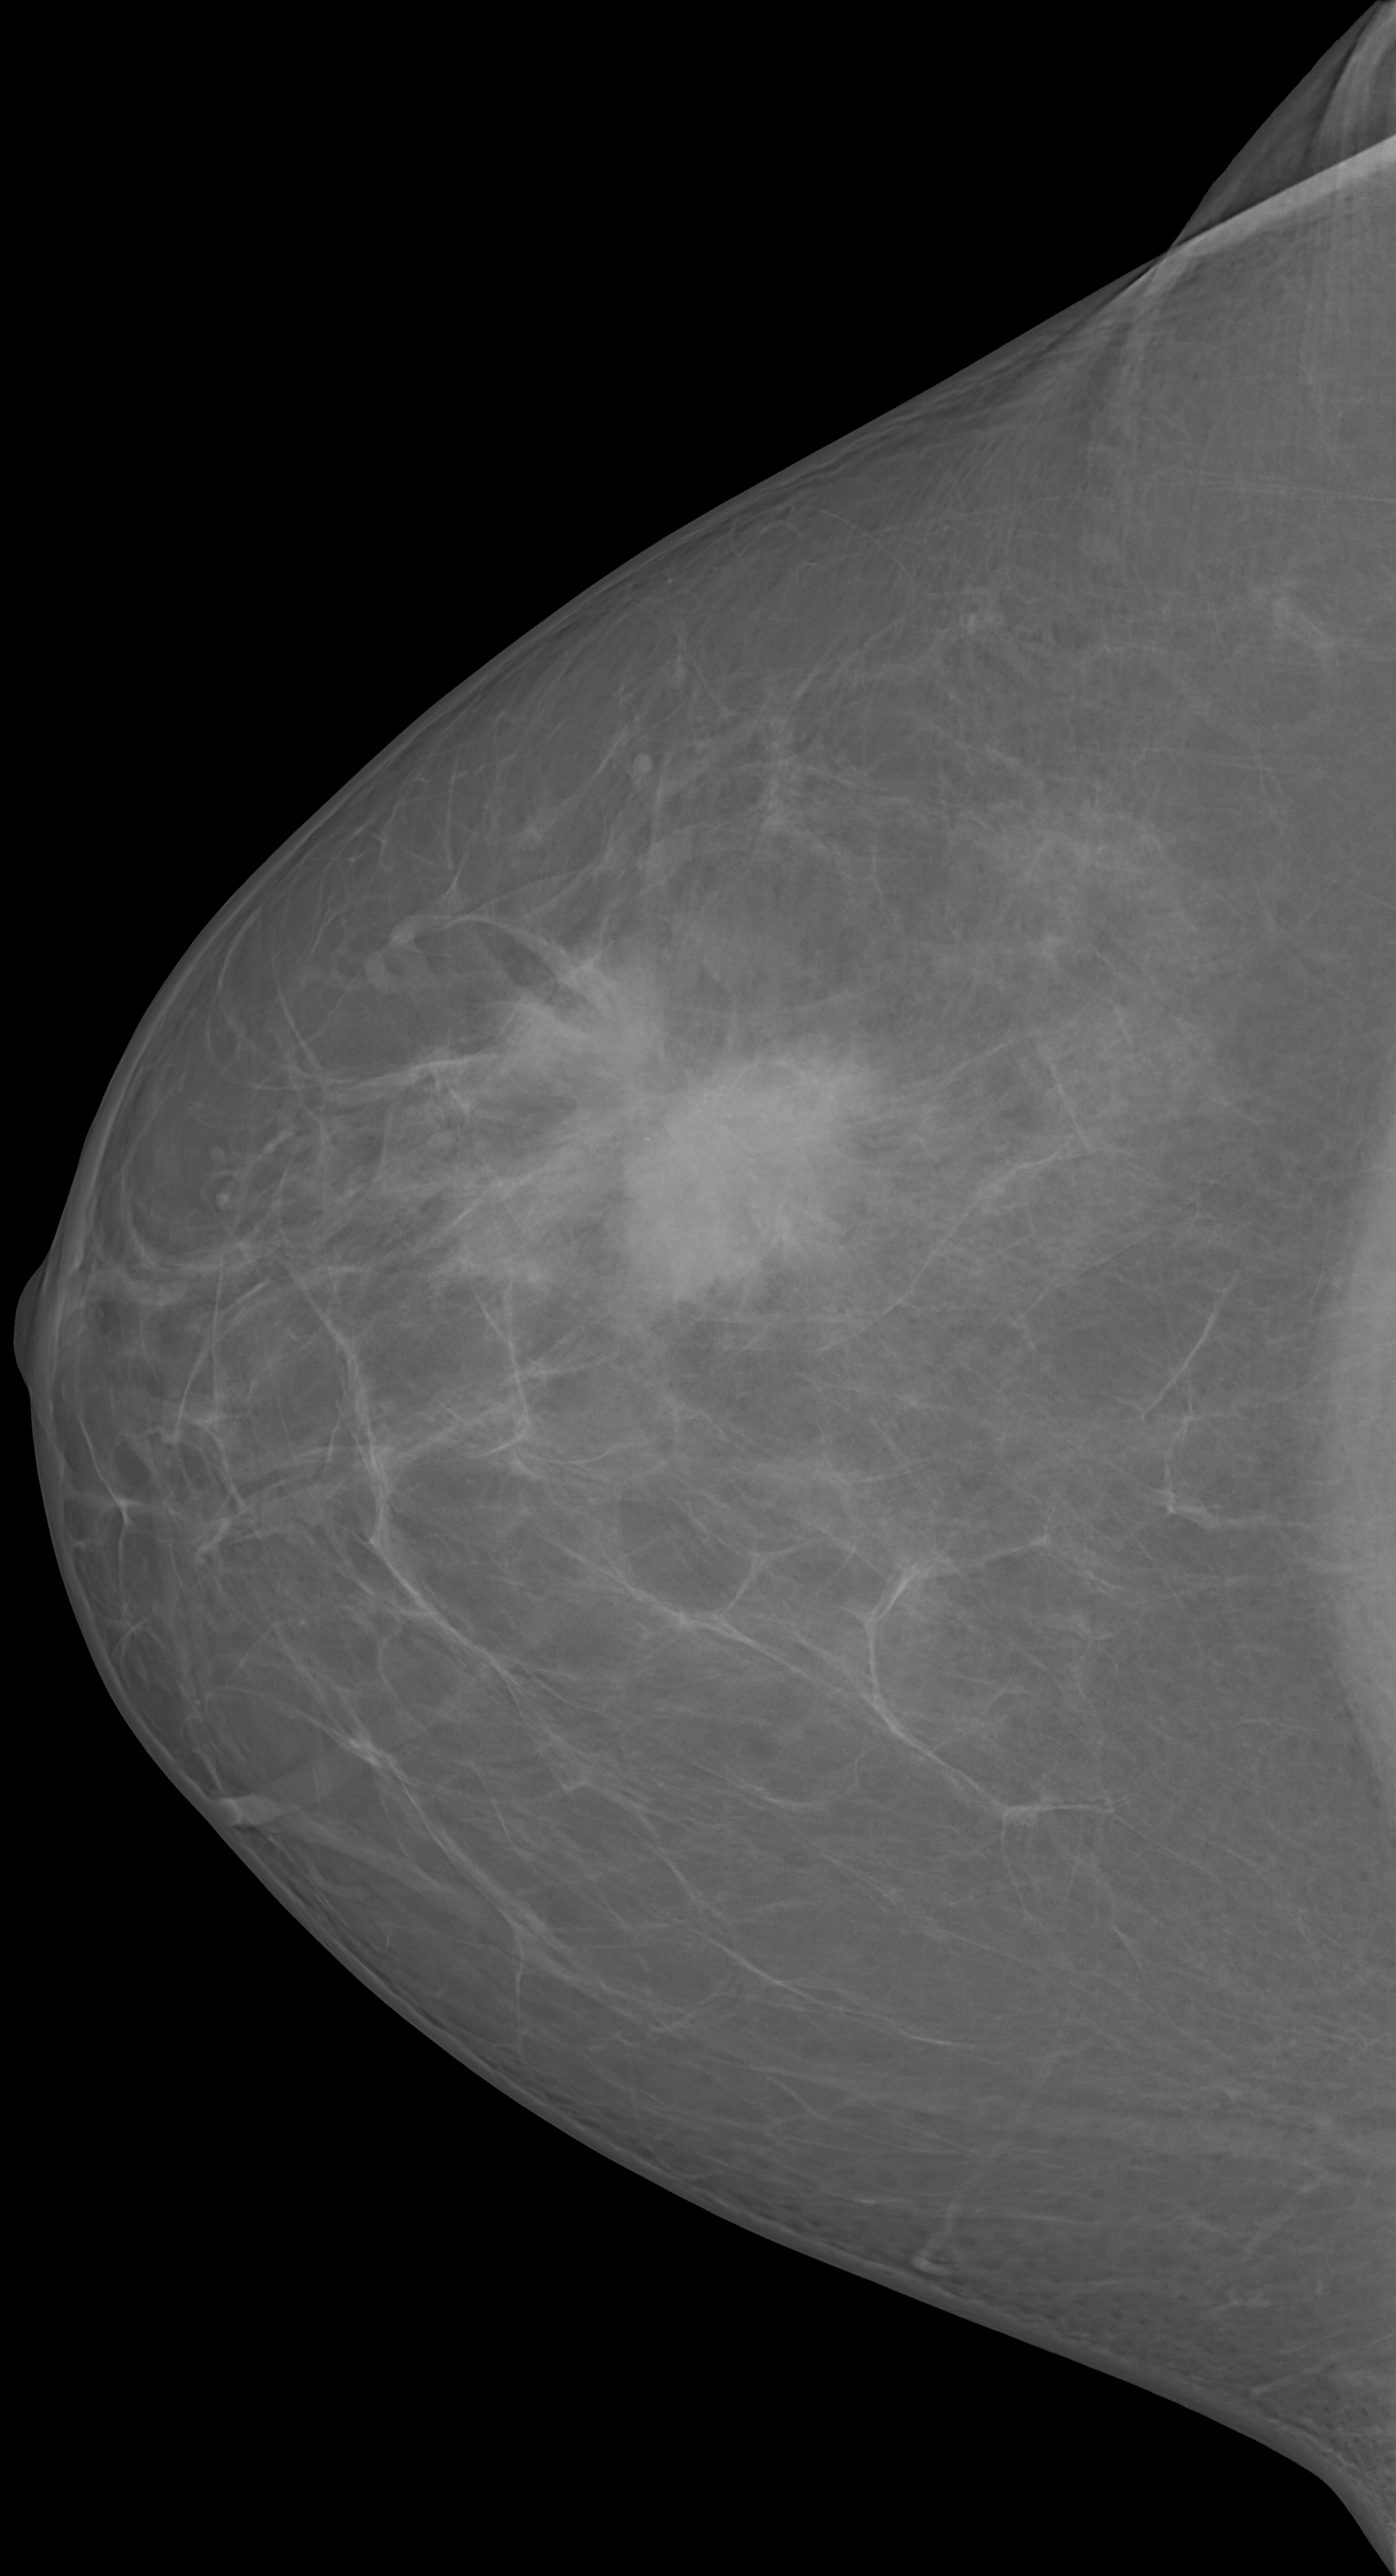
Right craniocaudal mammogram.
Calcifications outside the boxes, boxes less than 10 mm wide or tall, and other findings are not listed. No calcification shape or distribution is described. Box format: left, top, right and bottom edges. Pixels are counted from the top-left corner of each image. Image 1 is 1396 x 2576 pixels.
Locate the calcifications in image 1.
The radiologists marked microcalcifications in image 1: {"left": 602, "top": 1050, "right": 894, "bottom": 1318}.
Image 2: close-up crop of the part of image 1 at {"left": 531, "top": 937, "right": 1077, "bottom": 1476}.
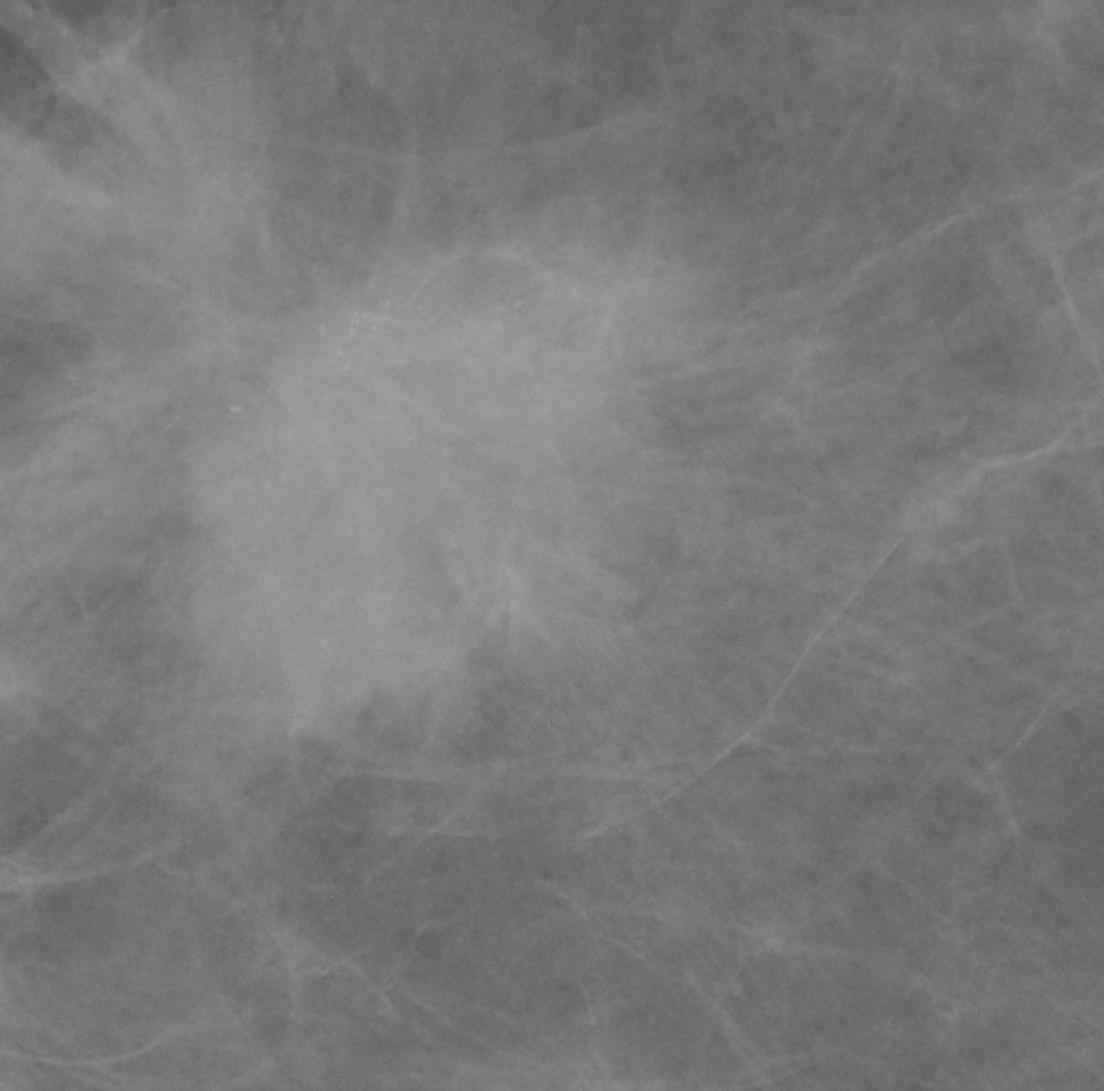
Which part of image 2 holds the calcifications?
The marked calcifications lie within {"left": 144, "top": 228, "right": 735, "bottom": 770} in image 2.